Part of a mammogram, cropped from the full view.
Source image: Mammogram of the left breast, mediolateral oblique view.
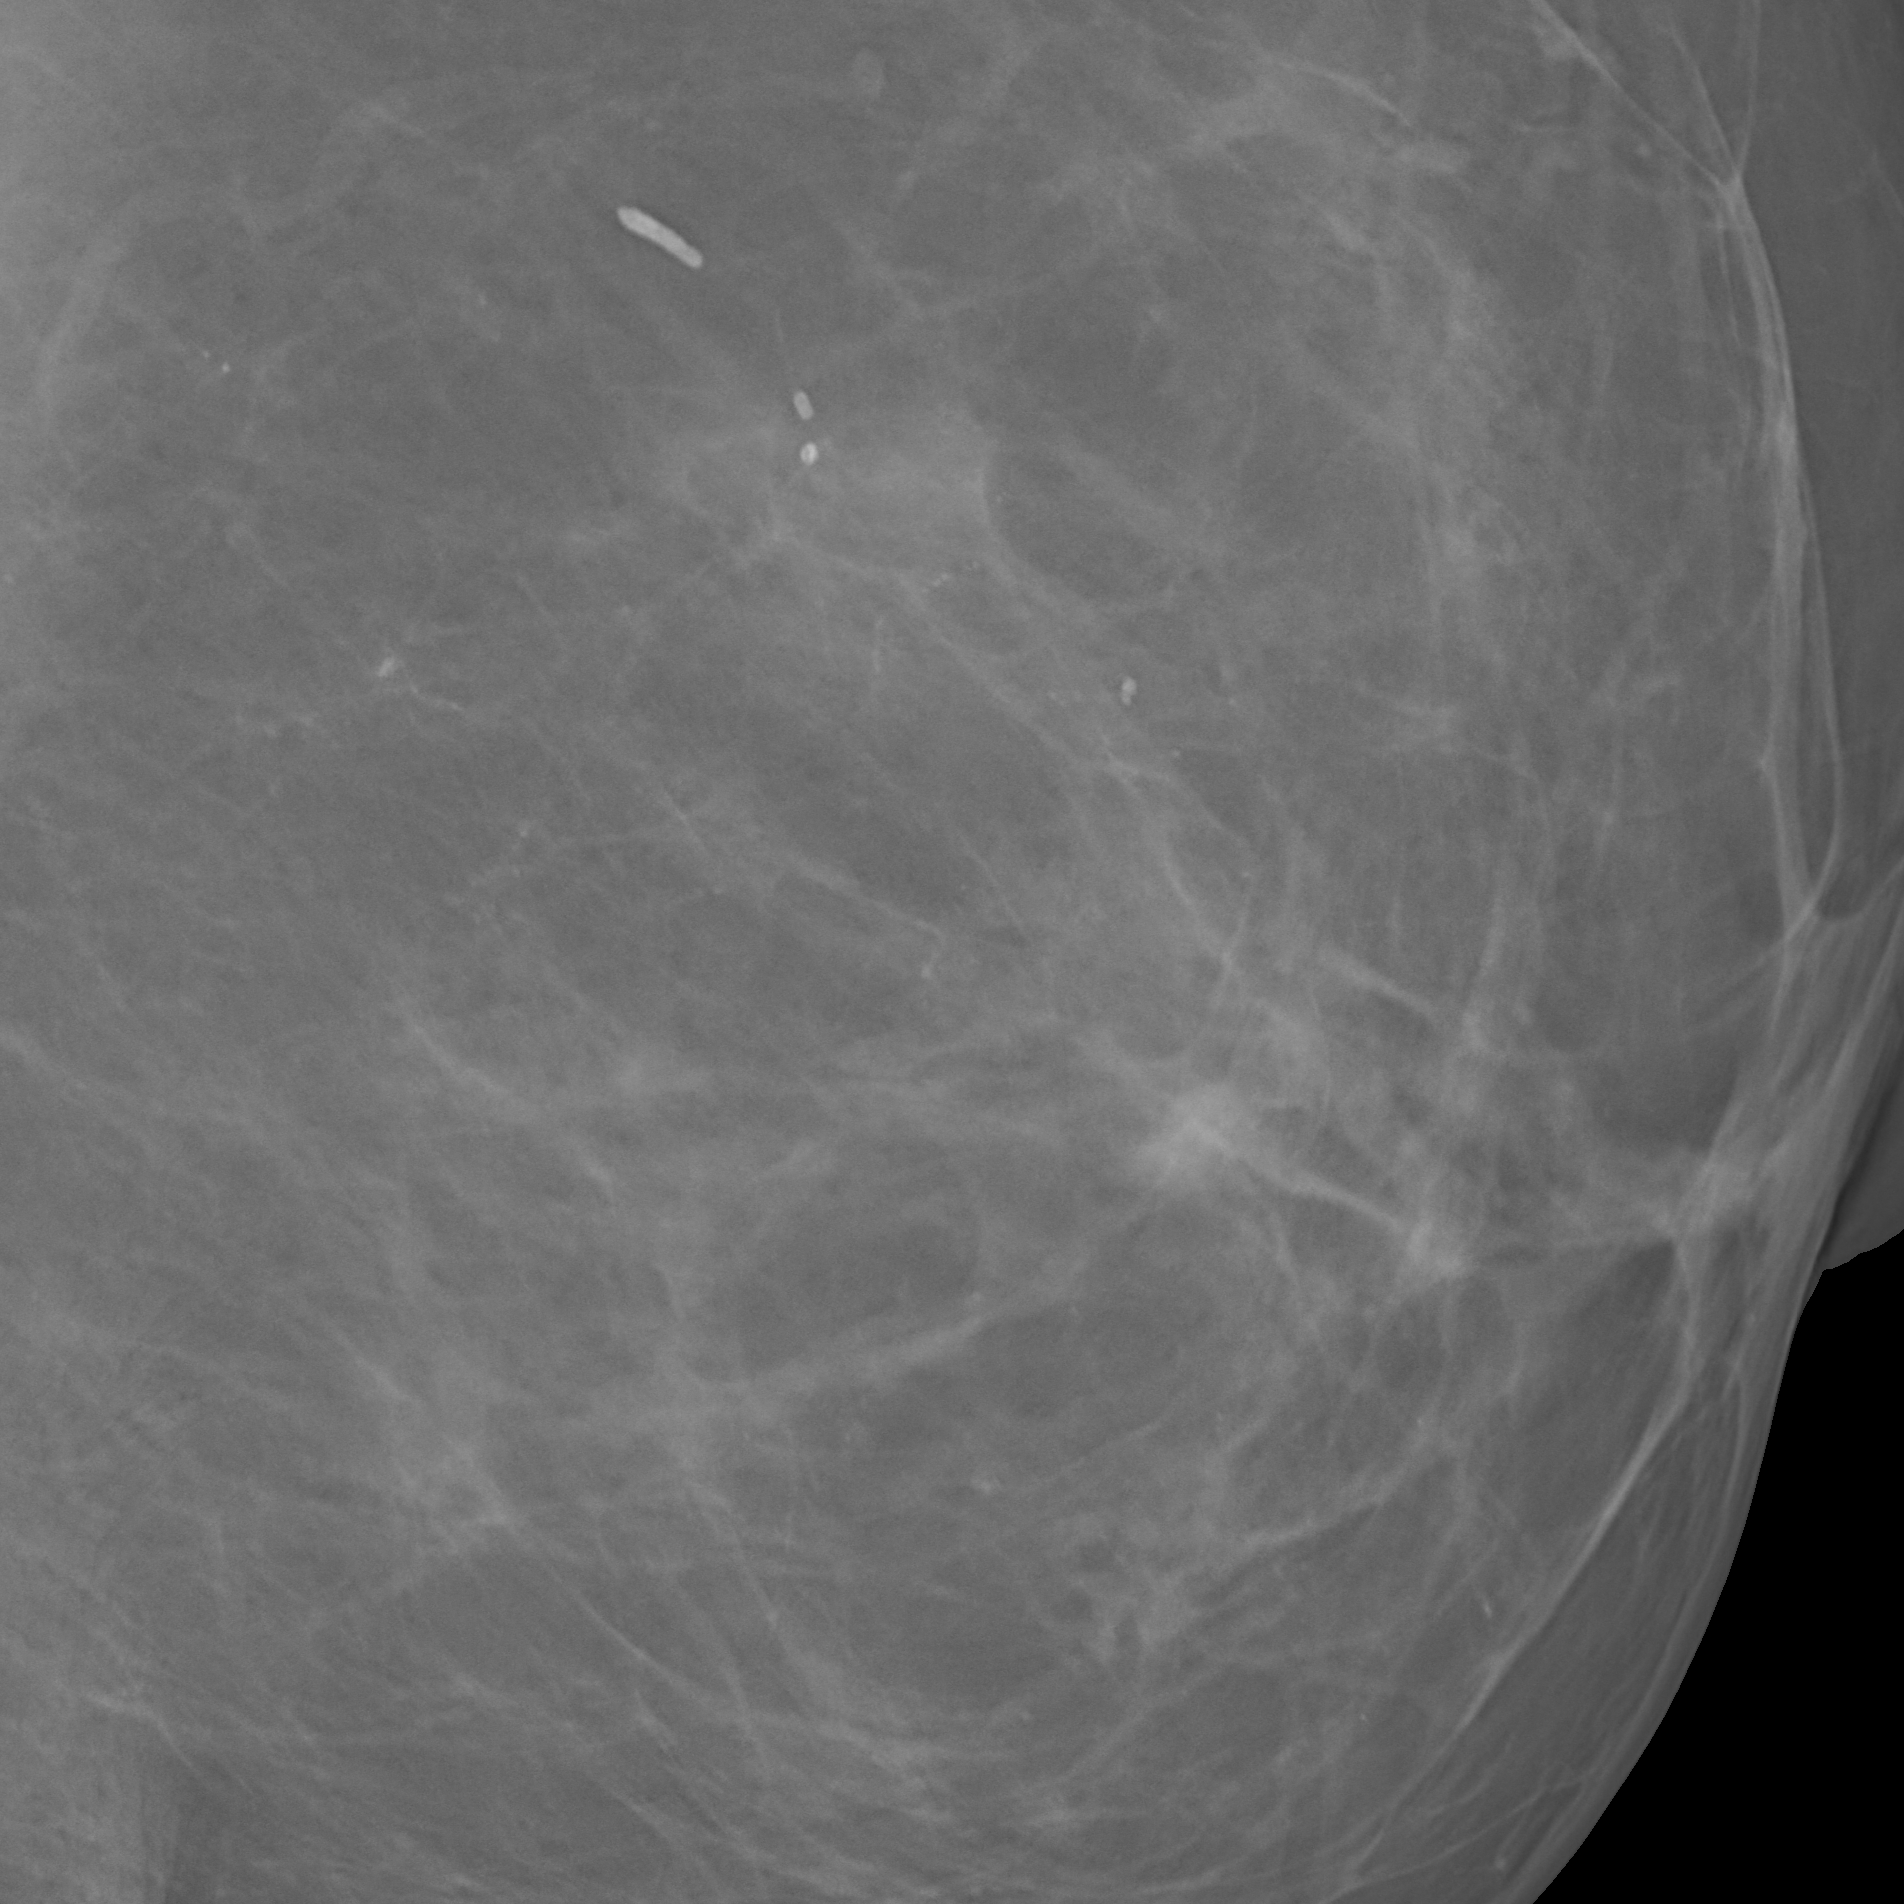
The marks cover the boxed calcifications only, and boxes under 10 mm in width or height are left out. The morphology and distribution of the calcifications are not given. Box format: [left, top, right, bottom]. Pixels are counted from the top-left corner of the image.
Marked: microcalcifications, at [57, 465, 1335, 1064].